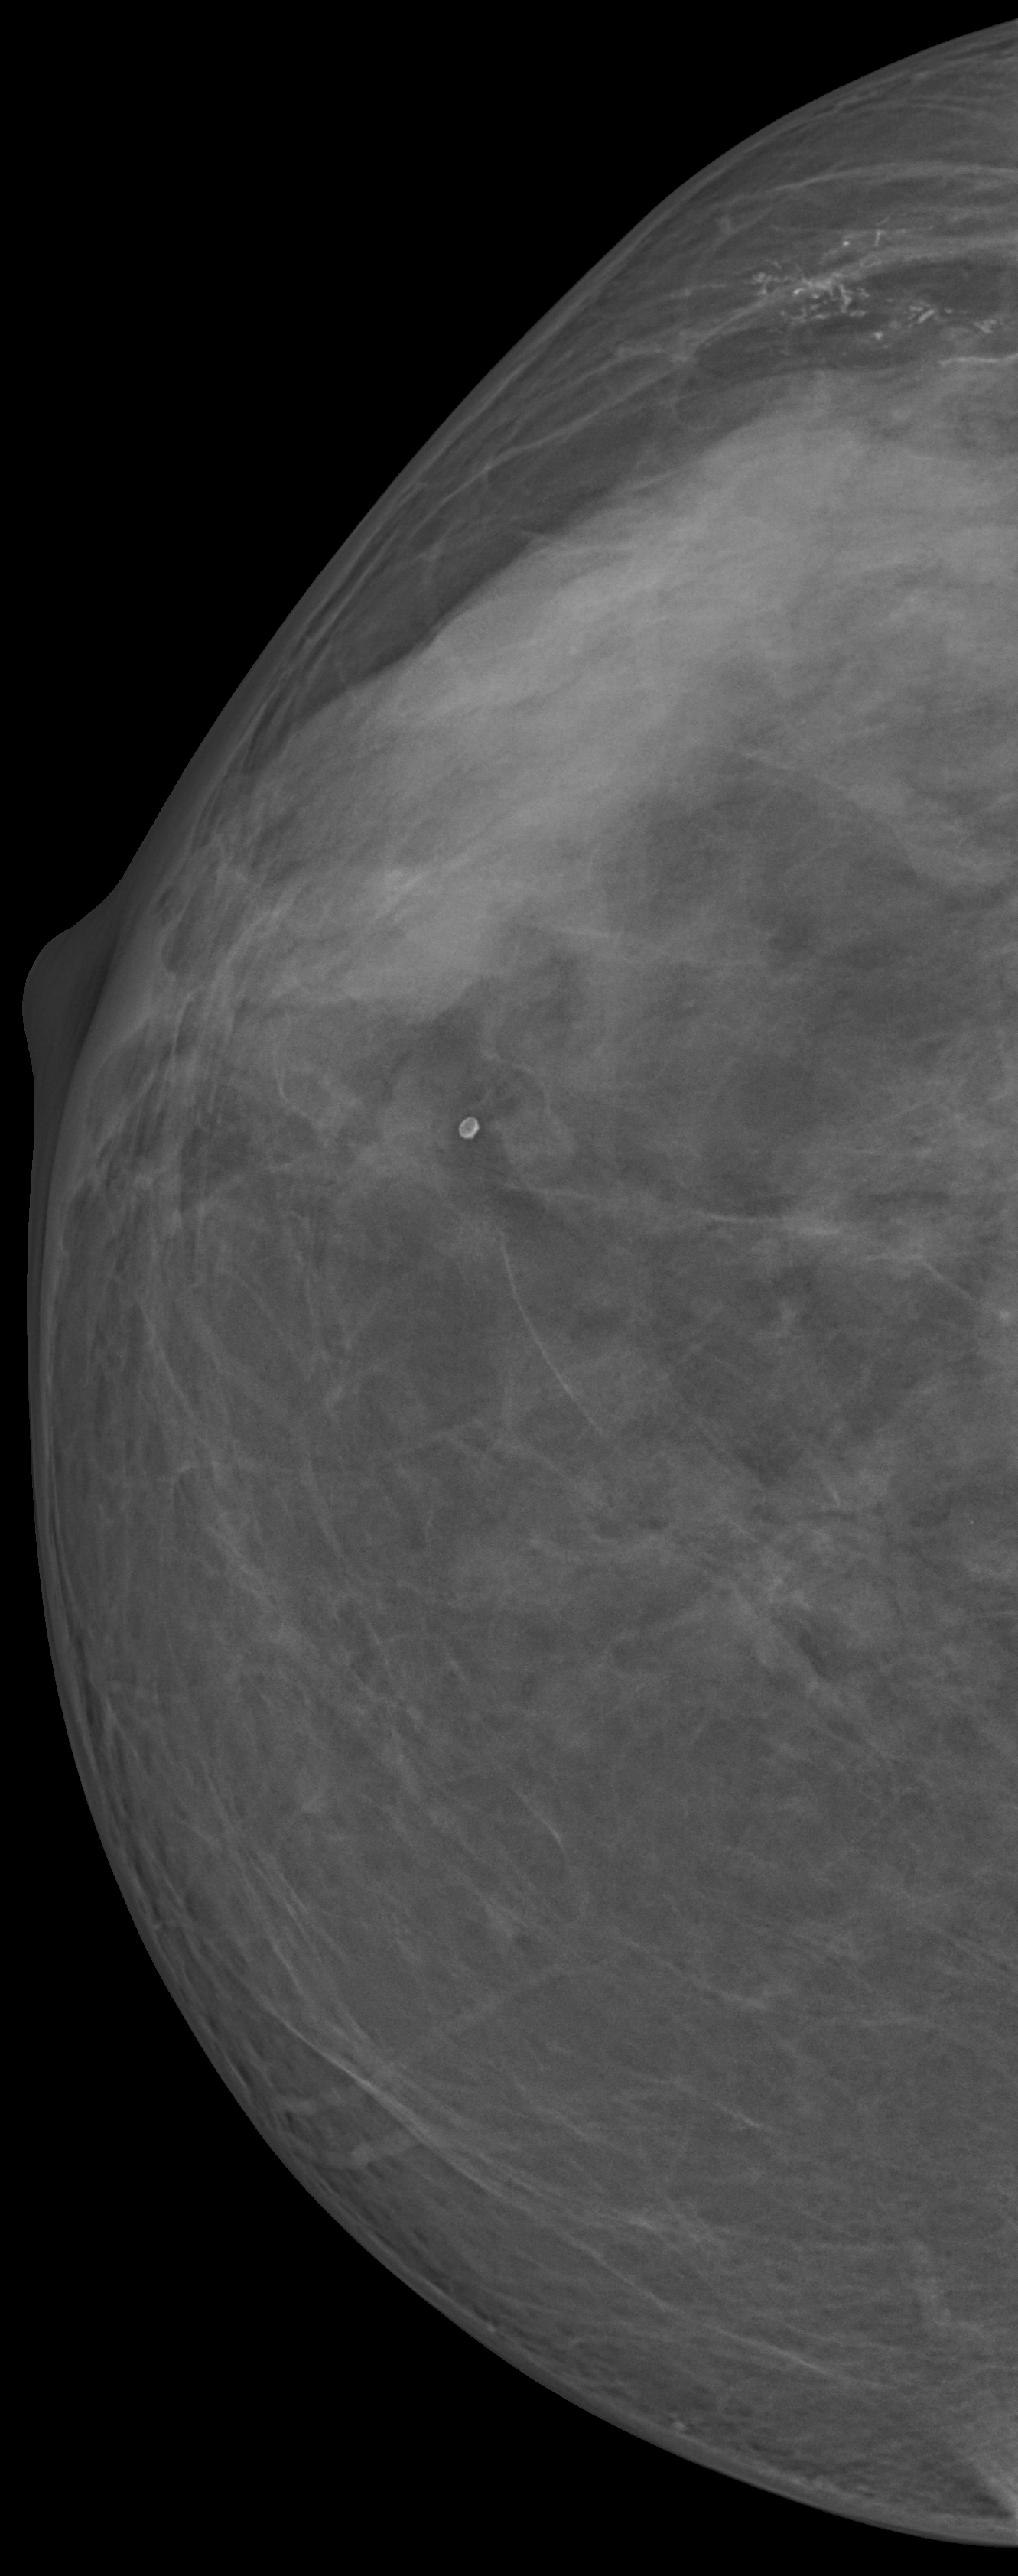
Craniocaudal (CC) view, right breast, digital mammogram.
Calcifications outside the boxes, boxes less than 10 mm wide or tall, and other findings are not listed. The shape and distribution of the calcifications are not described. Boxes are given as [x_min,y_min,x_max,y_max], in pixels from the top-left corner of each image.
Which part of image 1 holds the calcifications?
Calcifications are marked in image 1 (one box): [707,227,1010,418].
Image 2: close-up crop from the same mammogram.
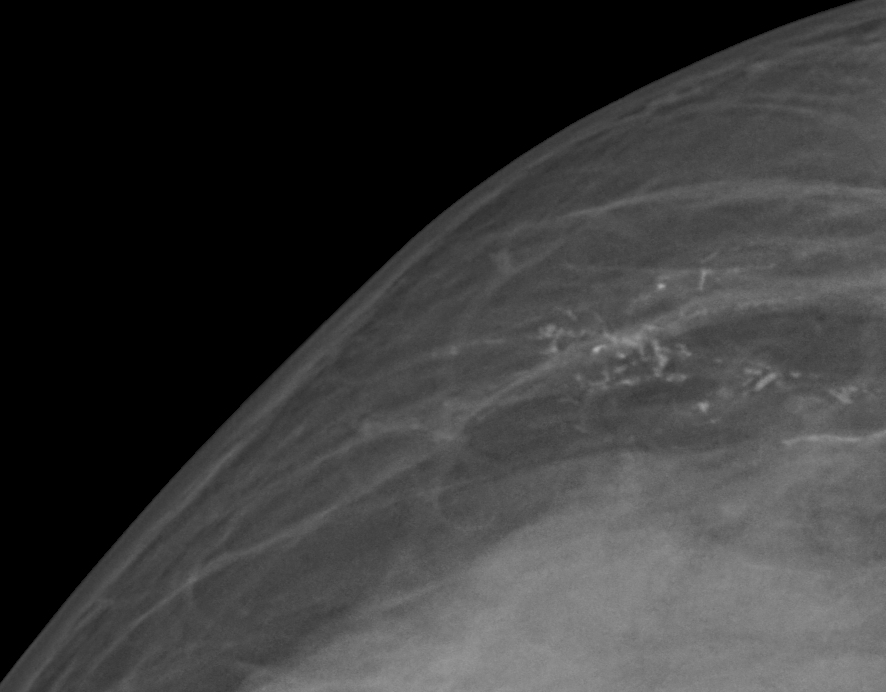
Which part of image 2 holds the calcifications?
In image 2, the box around the marked calcifications lies at [480,265,876,515].